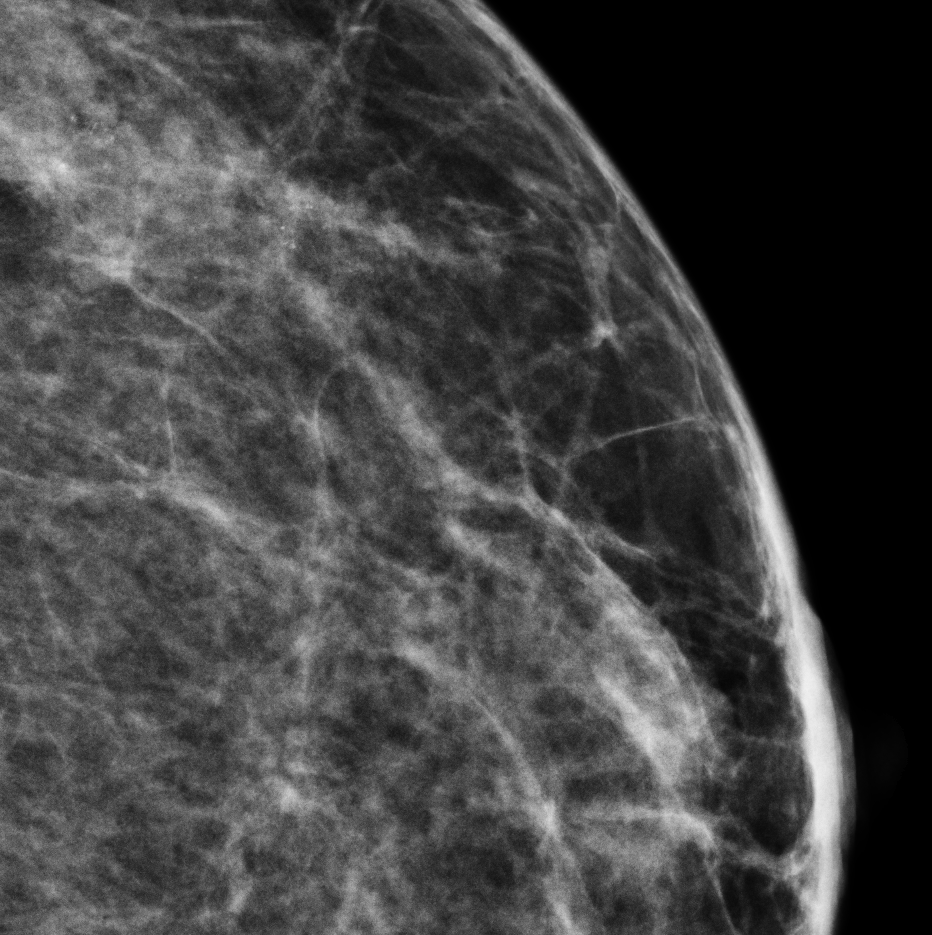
Close-up crop from a mammogram.
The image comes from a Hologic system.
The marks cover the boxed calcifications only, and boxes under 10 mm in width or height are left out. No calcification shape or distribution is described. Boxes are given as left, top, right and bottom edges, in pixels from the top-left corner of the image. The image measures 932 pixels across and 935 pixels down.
{"finding": "calcifications", "boxes": [{"left": 50, "top": 88, "right": 345, "bottom": 268}]}